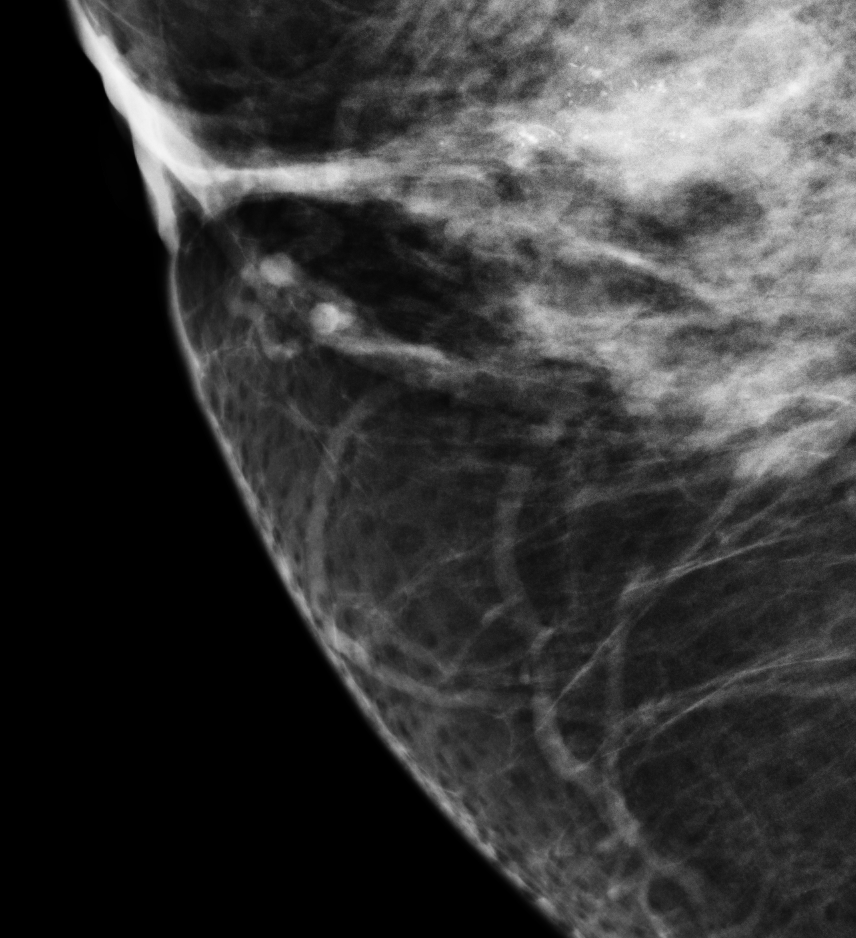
Close-up crop from a mammogram.
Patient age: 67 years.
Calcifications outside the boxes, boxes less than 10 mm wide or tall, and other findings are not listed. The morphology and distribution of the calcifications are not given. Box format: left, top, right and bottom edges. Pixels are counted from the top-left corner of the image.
Marked calcifications: {"left": 537, "top": 51, "right": 804, "bottom": 199}